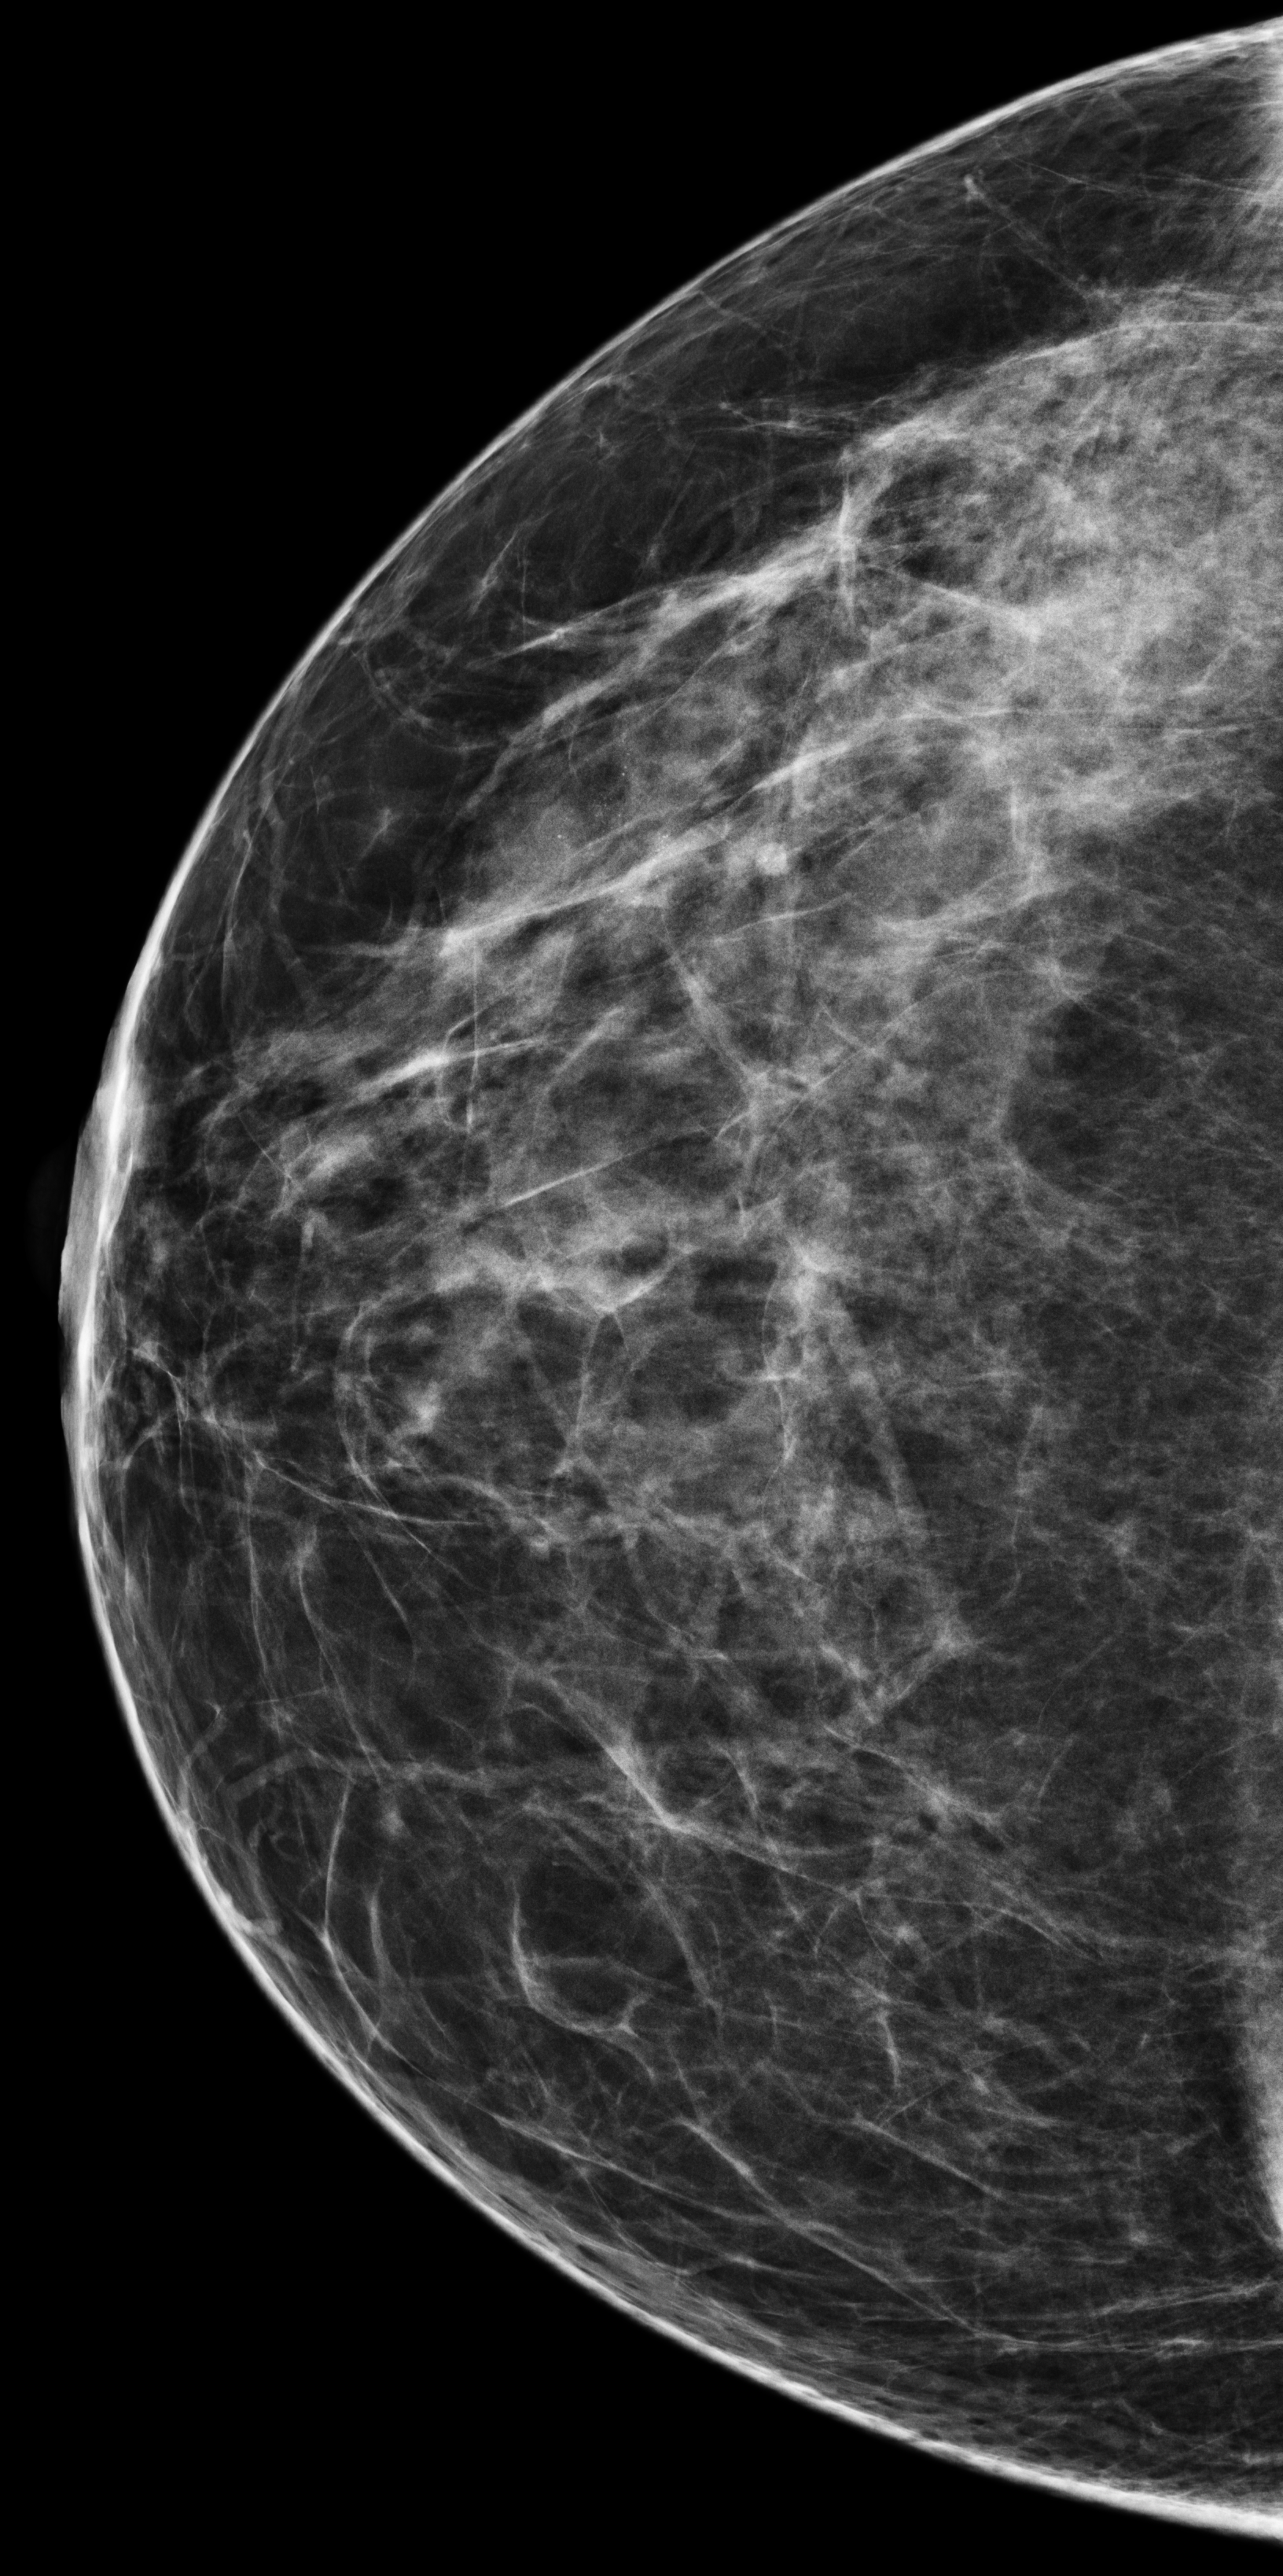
Mammogram of the right breast, CC view.
The image comes from a Hologic system.
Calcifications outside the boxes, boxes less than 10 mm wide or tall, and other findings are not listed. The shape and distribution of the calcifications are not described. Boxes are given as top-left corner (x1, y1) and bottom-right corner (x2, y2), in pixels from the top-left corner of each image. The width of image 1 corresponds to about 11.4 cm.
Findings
Marked in image 1: microcalcifications, at {"x1": 536, "y1": 742, "x2": 688, "y2": 945}.
The box measures about 14 x 18 mm (width x height).
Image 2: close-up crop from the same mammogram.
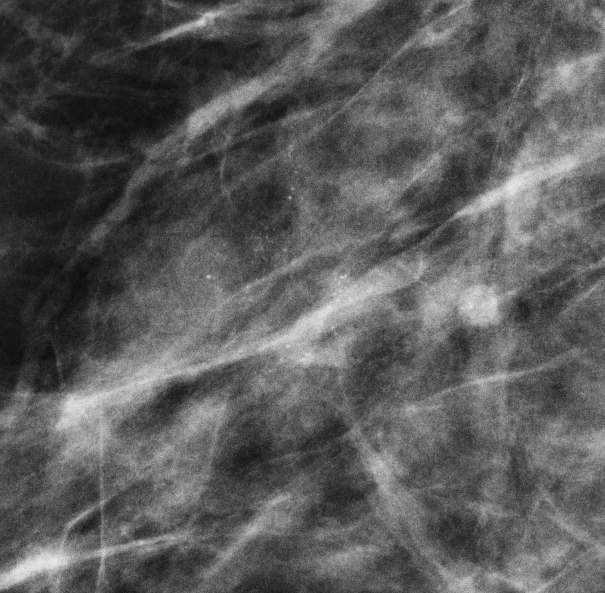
The marked calcifications lie within {"x1": 179, "y1": 157, "x2": 372, "y2": 415} in image 2.